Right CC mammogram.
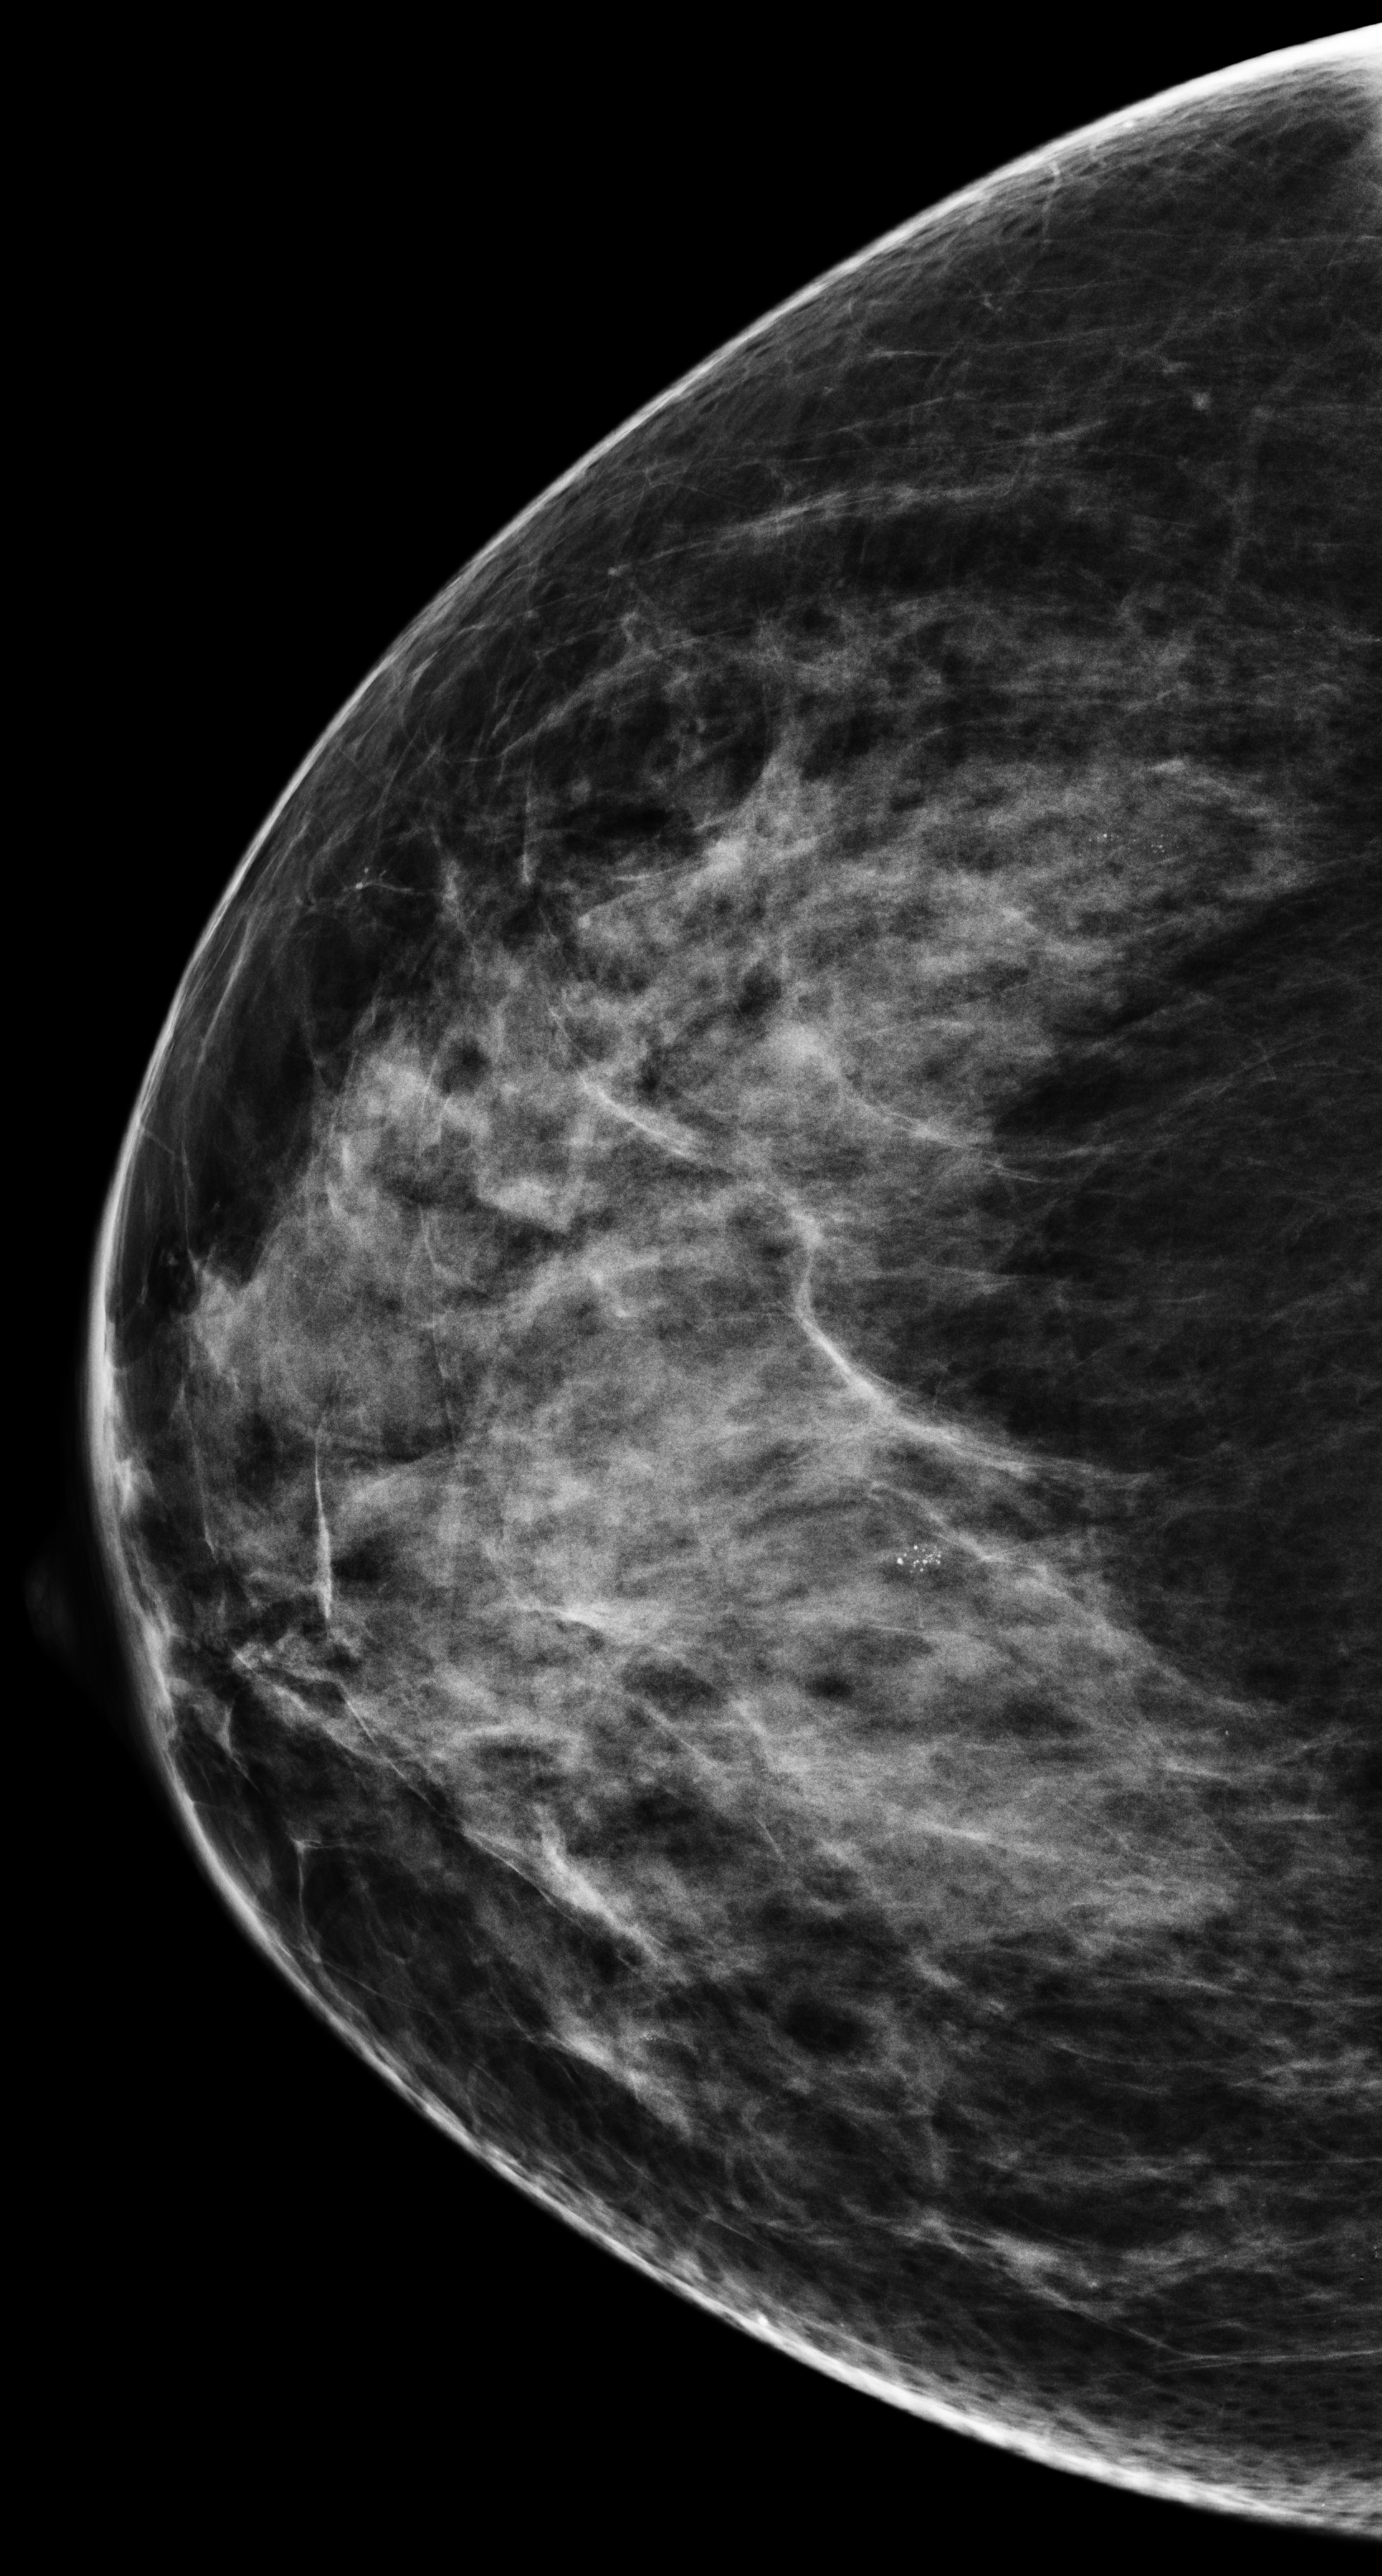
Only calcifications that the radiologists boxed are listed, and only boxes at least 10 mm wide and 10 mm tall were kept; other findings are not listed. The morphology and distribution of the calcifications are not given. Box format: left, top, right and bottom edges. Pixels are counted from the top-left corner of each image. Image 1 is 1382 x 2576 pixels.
Marked microcalcifications in image 1: (left=773, top=1481, right=1033, bottom=1670); (left=991, top=756, right=1245, bottom=937)
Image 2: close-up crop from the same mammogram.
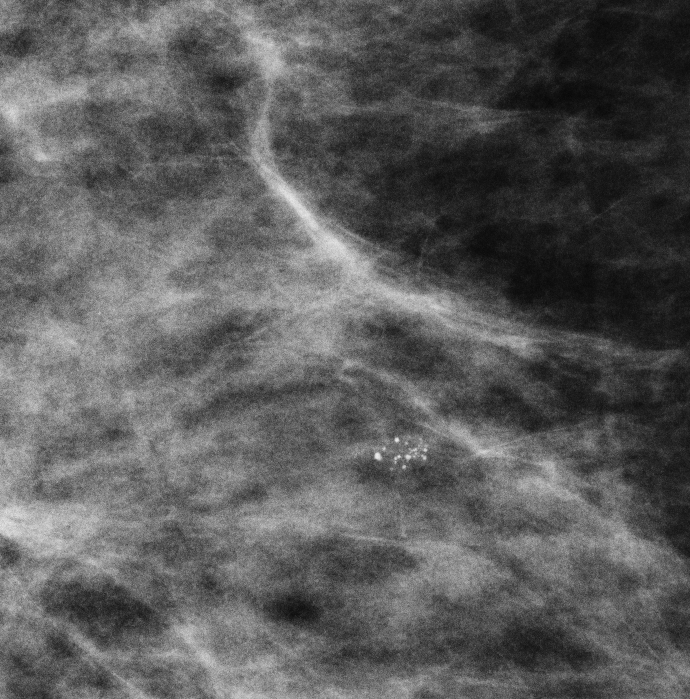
Marked microcalcifications in image 2: (left=224, top=359, right=539, bottom=588)
Image 2 contains the first of the boxes listed for image 1.
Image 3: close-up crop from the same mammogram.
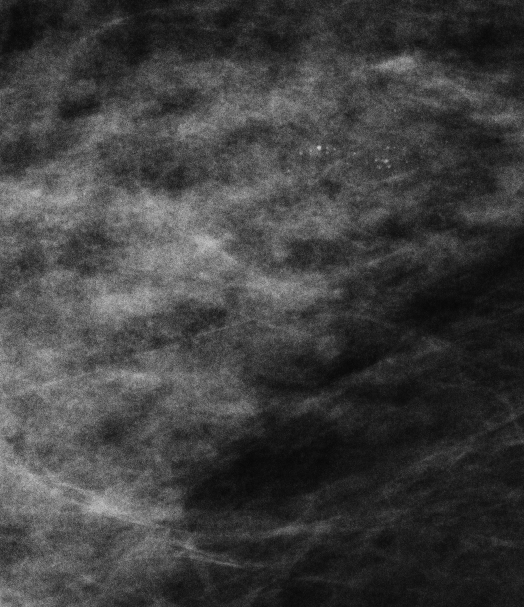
Marked microcalcifications in image 3: (left=181, top=51, right=488, bottom=270)
Image 3 contains the second of the boxes listed for image 1.